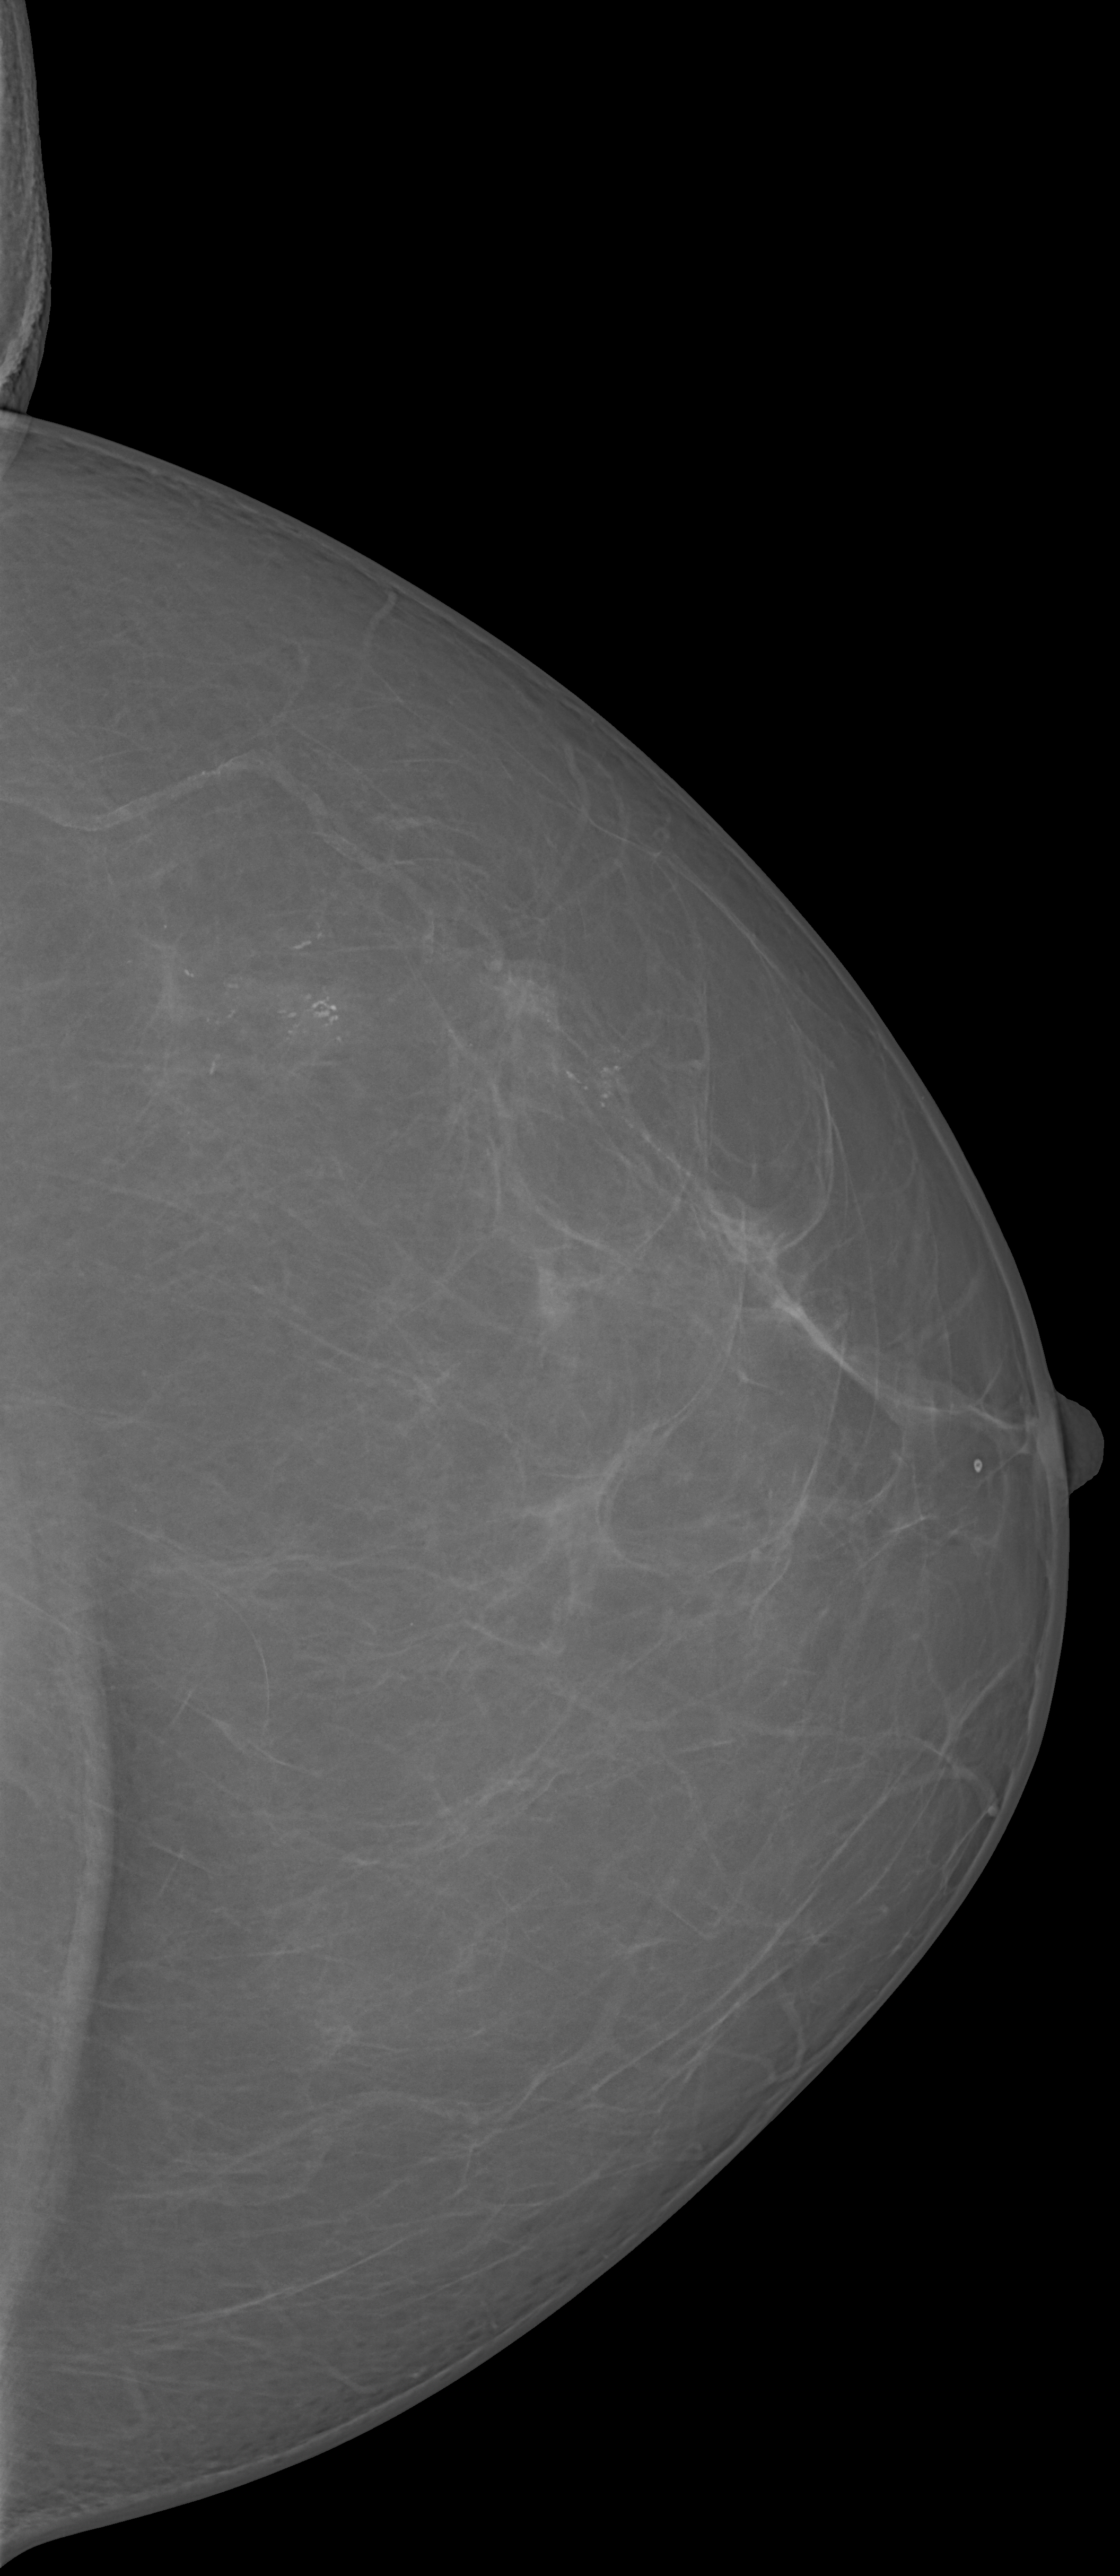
Craniocaudal (CC) view, left breast, digital mammogram.
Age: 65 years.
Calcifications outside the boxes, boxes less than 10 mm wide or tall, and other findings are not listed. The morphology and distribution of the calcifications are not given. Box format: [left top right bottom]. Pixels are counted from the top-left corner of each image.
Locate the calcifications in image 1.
Microcalcifications are marked in image 1 (one box): [115 914 732 1207].
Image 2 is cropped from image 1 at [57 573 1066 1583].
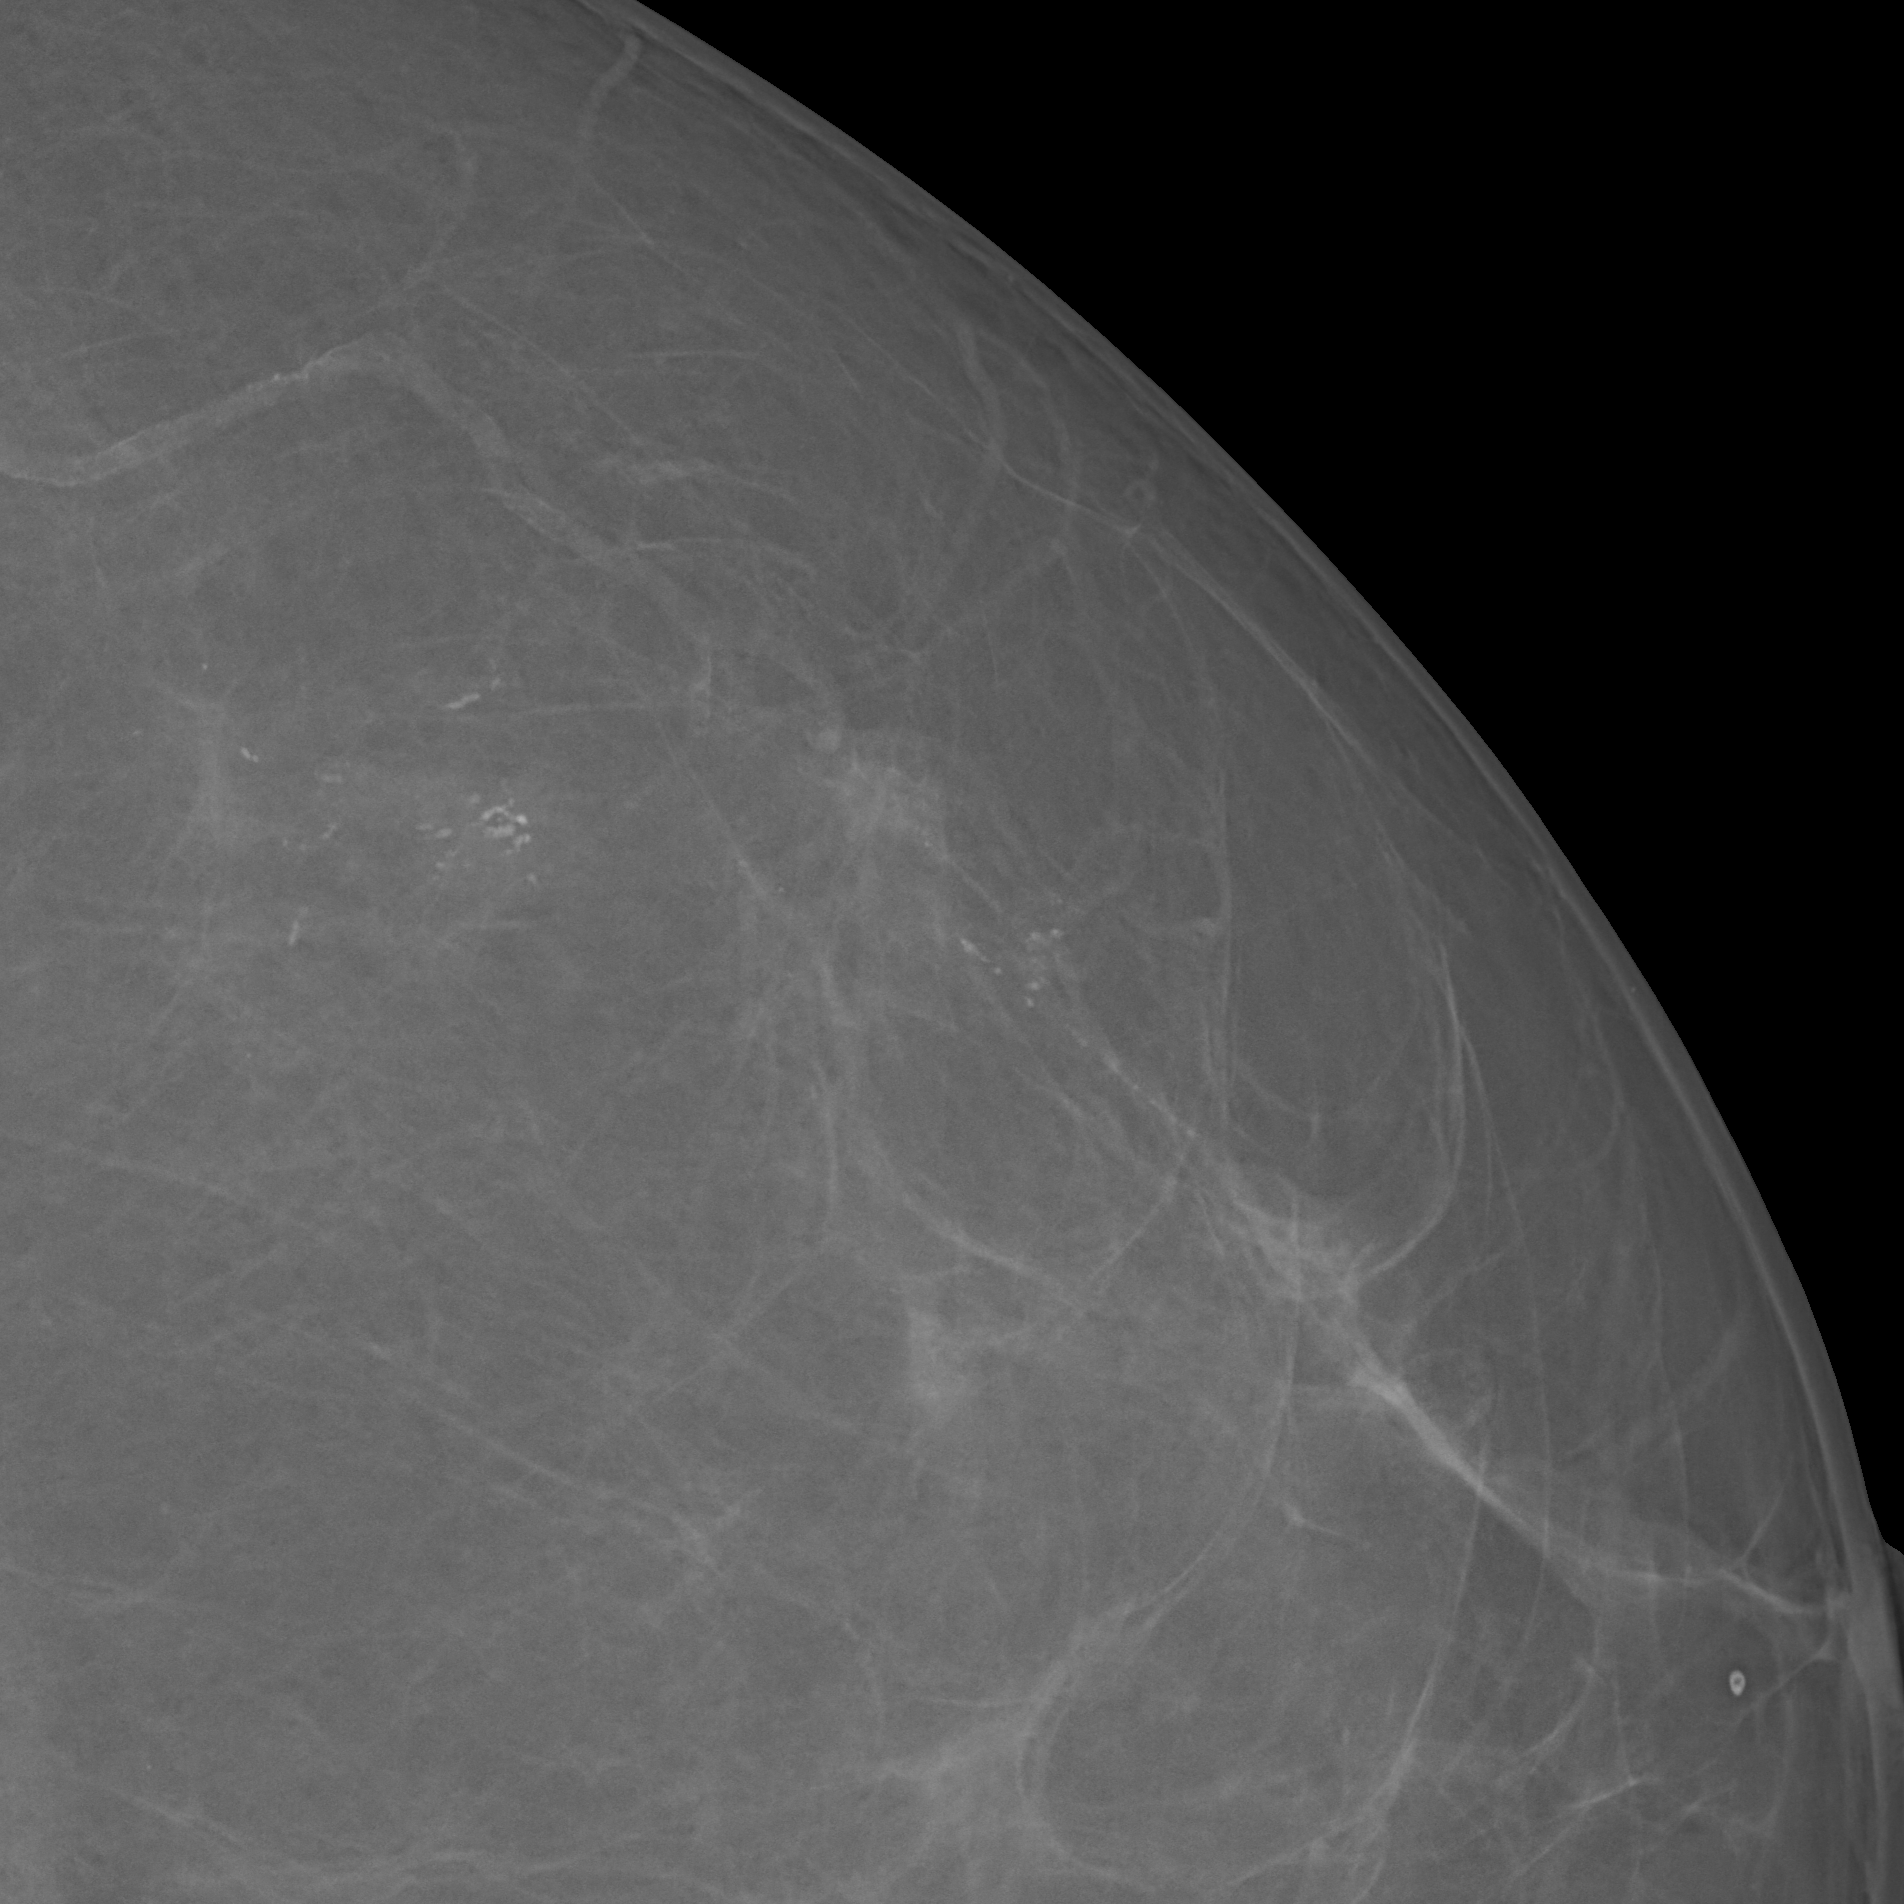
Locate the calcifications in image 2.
In image 2, the box around the marked calcifications lies at [109 643 1273 1195].